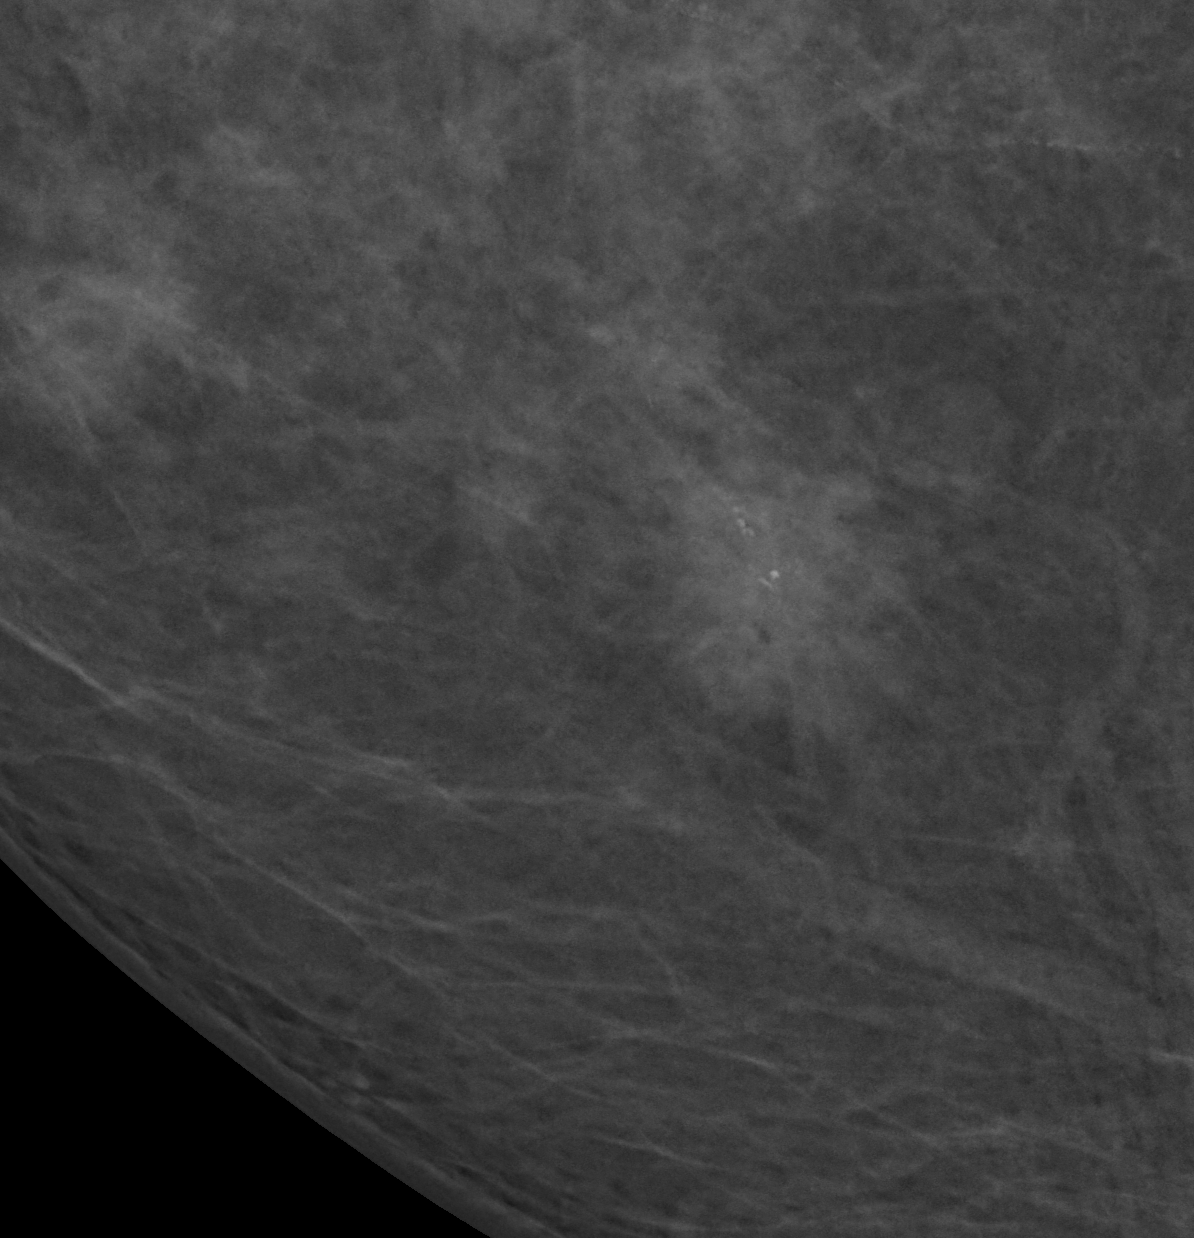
Cropped detail of a digital mammogram.
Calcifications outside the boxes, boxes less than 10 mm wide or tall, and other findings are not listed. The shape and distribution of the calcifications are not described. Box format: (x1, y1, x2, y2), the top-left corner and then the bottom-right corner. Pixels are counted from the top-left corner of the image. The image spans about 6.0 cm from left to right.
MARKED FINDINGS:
Marked: microcalcifications, at (648, 447, 941, 755).
Size of the box: about 15 x 15 mm (width x height).